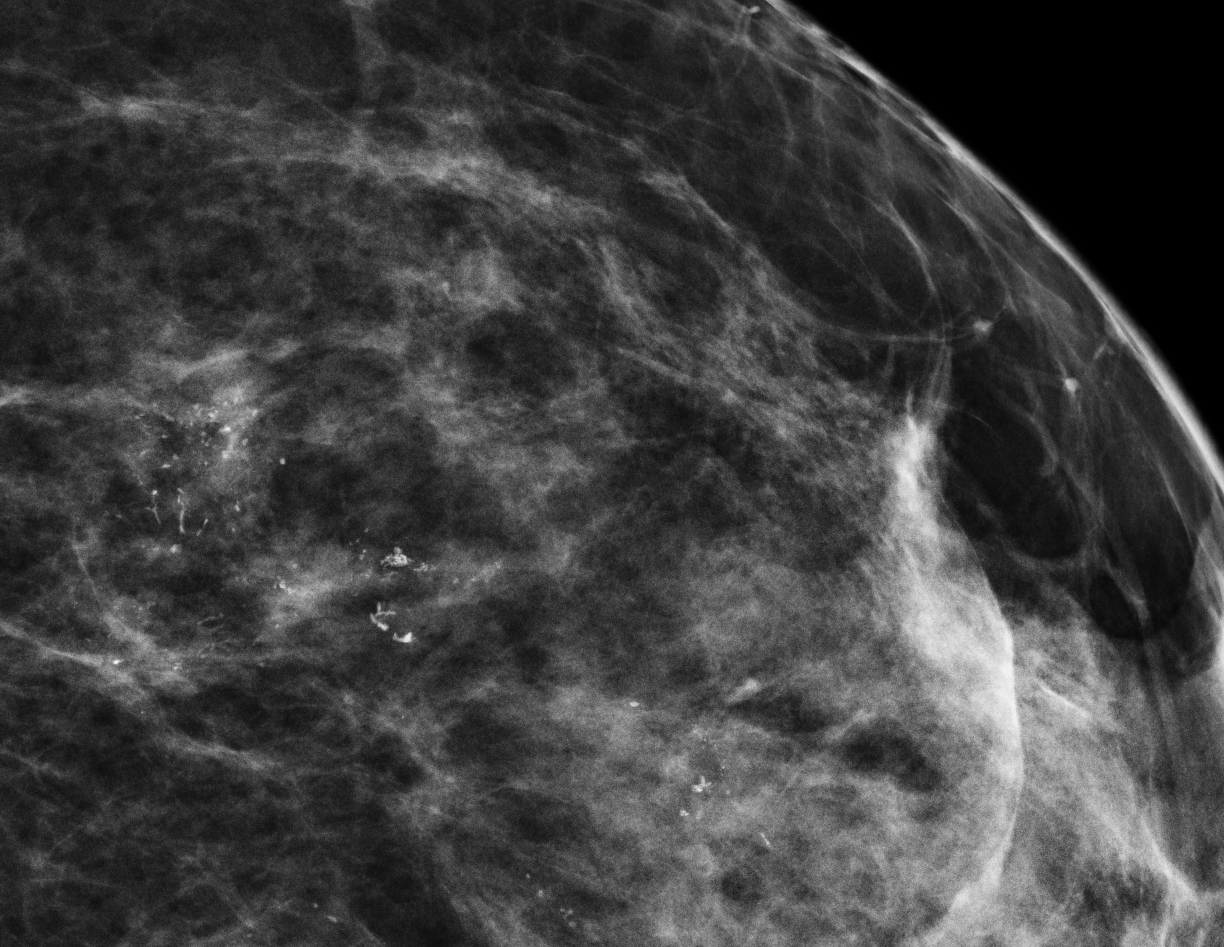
This image is cropped from a mammogram.
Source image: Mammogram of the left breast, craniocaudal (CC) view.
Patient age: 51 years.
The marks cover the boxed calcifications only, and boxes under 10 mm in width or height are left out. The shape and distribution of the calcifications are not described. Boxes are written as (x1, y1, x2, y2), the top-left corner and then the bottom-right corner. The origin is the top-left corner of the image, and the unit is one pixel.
Marked: microcalcifications, at (117, 364, 475, 673).